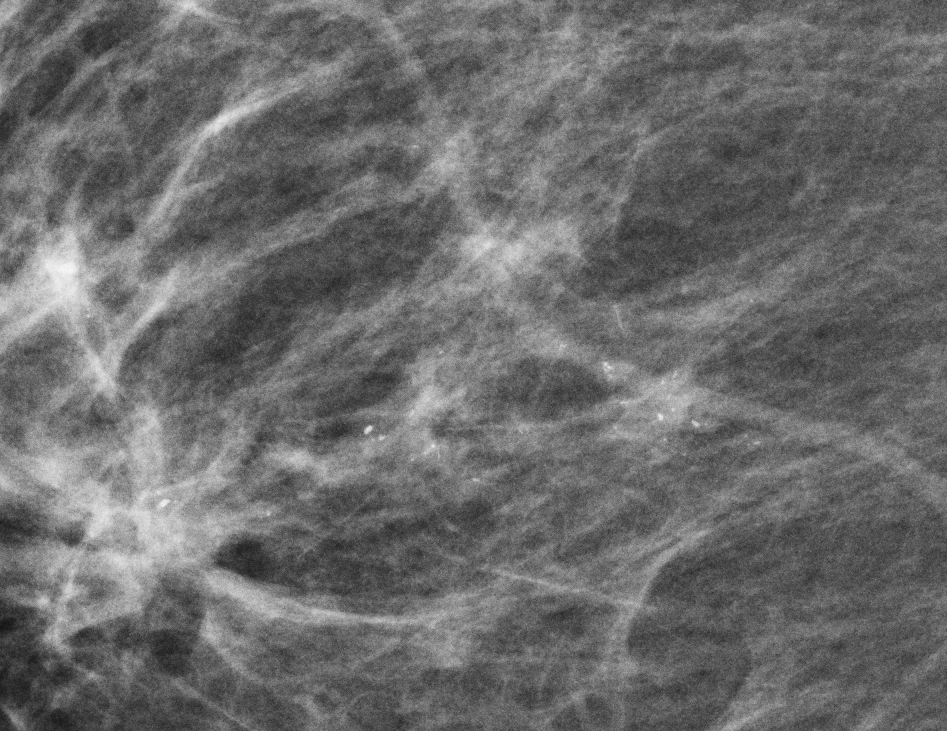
This image is cropped from a mammogram.
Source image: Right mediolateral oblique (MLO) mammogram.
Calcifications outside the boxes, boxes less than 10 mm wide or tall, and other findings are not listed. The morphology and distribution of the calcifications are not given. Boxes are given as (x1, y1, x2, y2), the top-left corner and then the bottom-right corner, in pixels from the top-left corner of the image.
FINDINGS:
Marked: calcifications, at (539, 340, 773, 491).